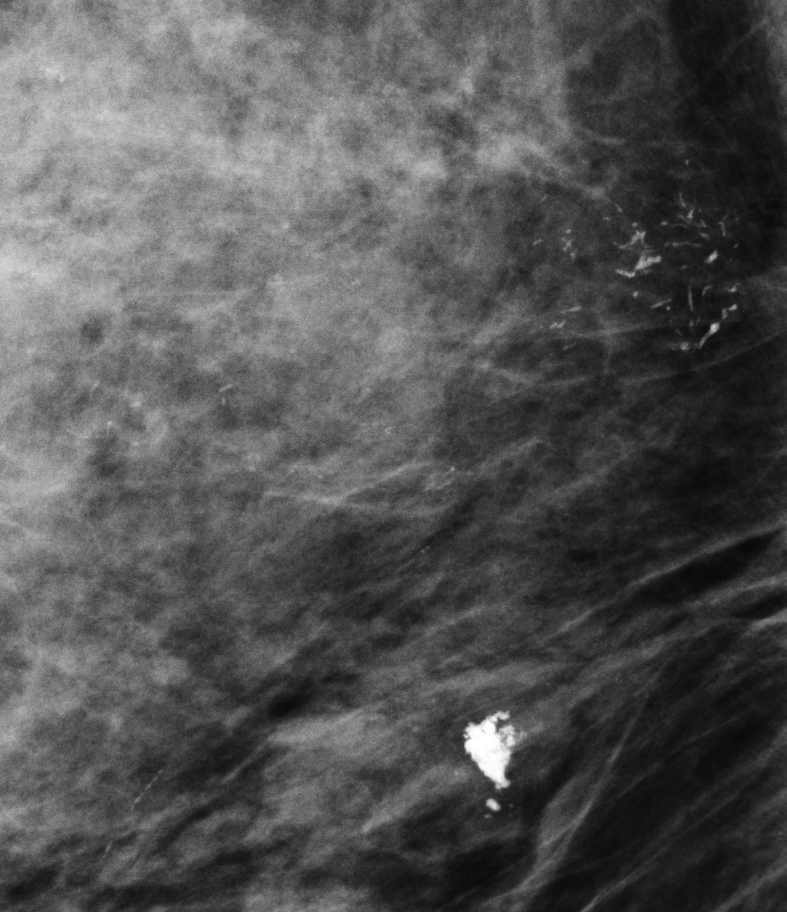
This image is cropped from a mammogram.
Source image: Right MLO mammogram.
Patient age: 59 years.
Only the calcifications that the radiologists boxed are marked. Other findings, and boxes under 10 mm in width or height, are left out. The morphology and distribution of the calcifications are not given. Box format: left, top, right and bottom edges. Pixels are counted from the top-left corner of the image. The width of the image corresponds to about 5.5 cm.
Marked: calcifications, at {"left": 60, "top": 333, "right": 262, "bottom": 485} and {"left": 498, "top": 154, "right": 772, "bottom": 392}.
The boxes measure about 14 x 11 mm and 19 x 17 mm (width x height).